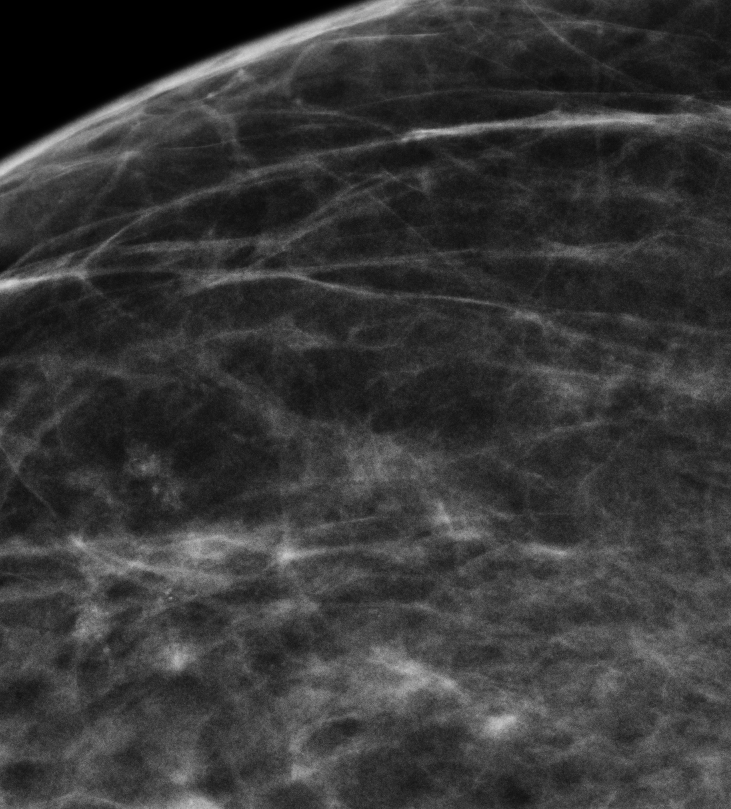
Close-up crop from a mammogram.
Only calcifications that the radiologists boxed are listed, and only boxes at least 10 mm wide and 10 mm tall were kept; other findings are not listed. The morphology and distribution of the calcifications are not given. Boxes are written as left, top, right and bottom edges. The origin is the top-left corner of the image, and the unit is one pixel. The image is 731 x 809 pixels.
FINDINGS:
Marked: calcifications, at {"left": 33, "top": 432, "right": 225, "bottom": 693}.